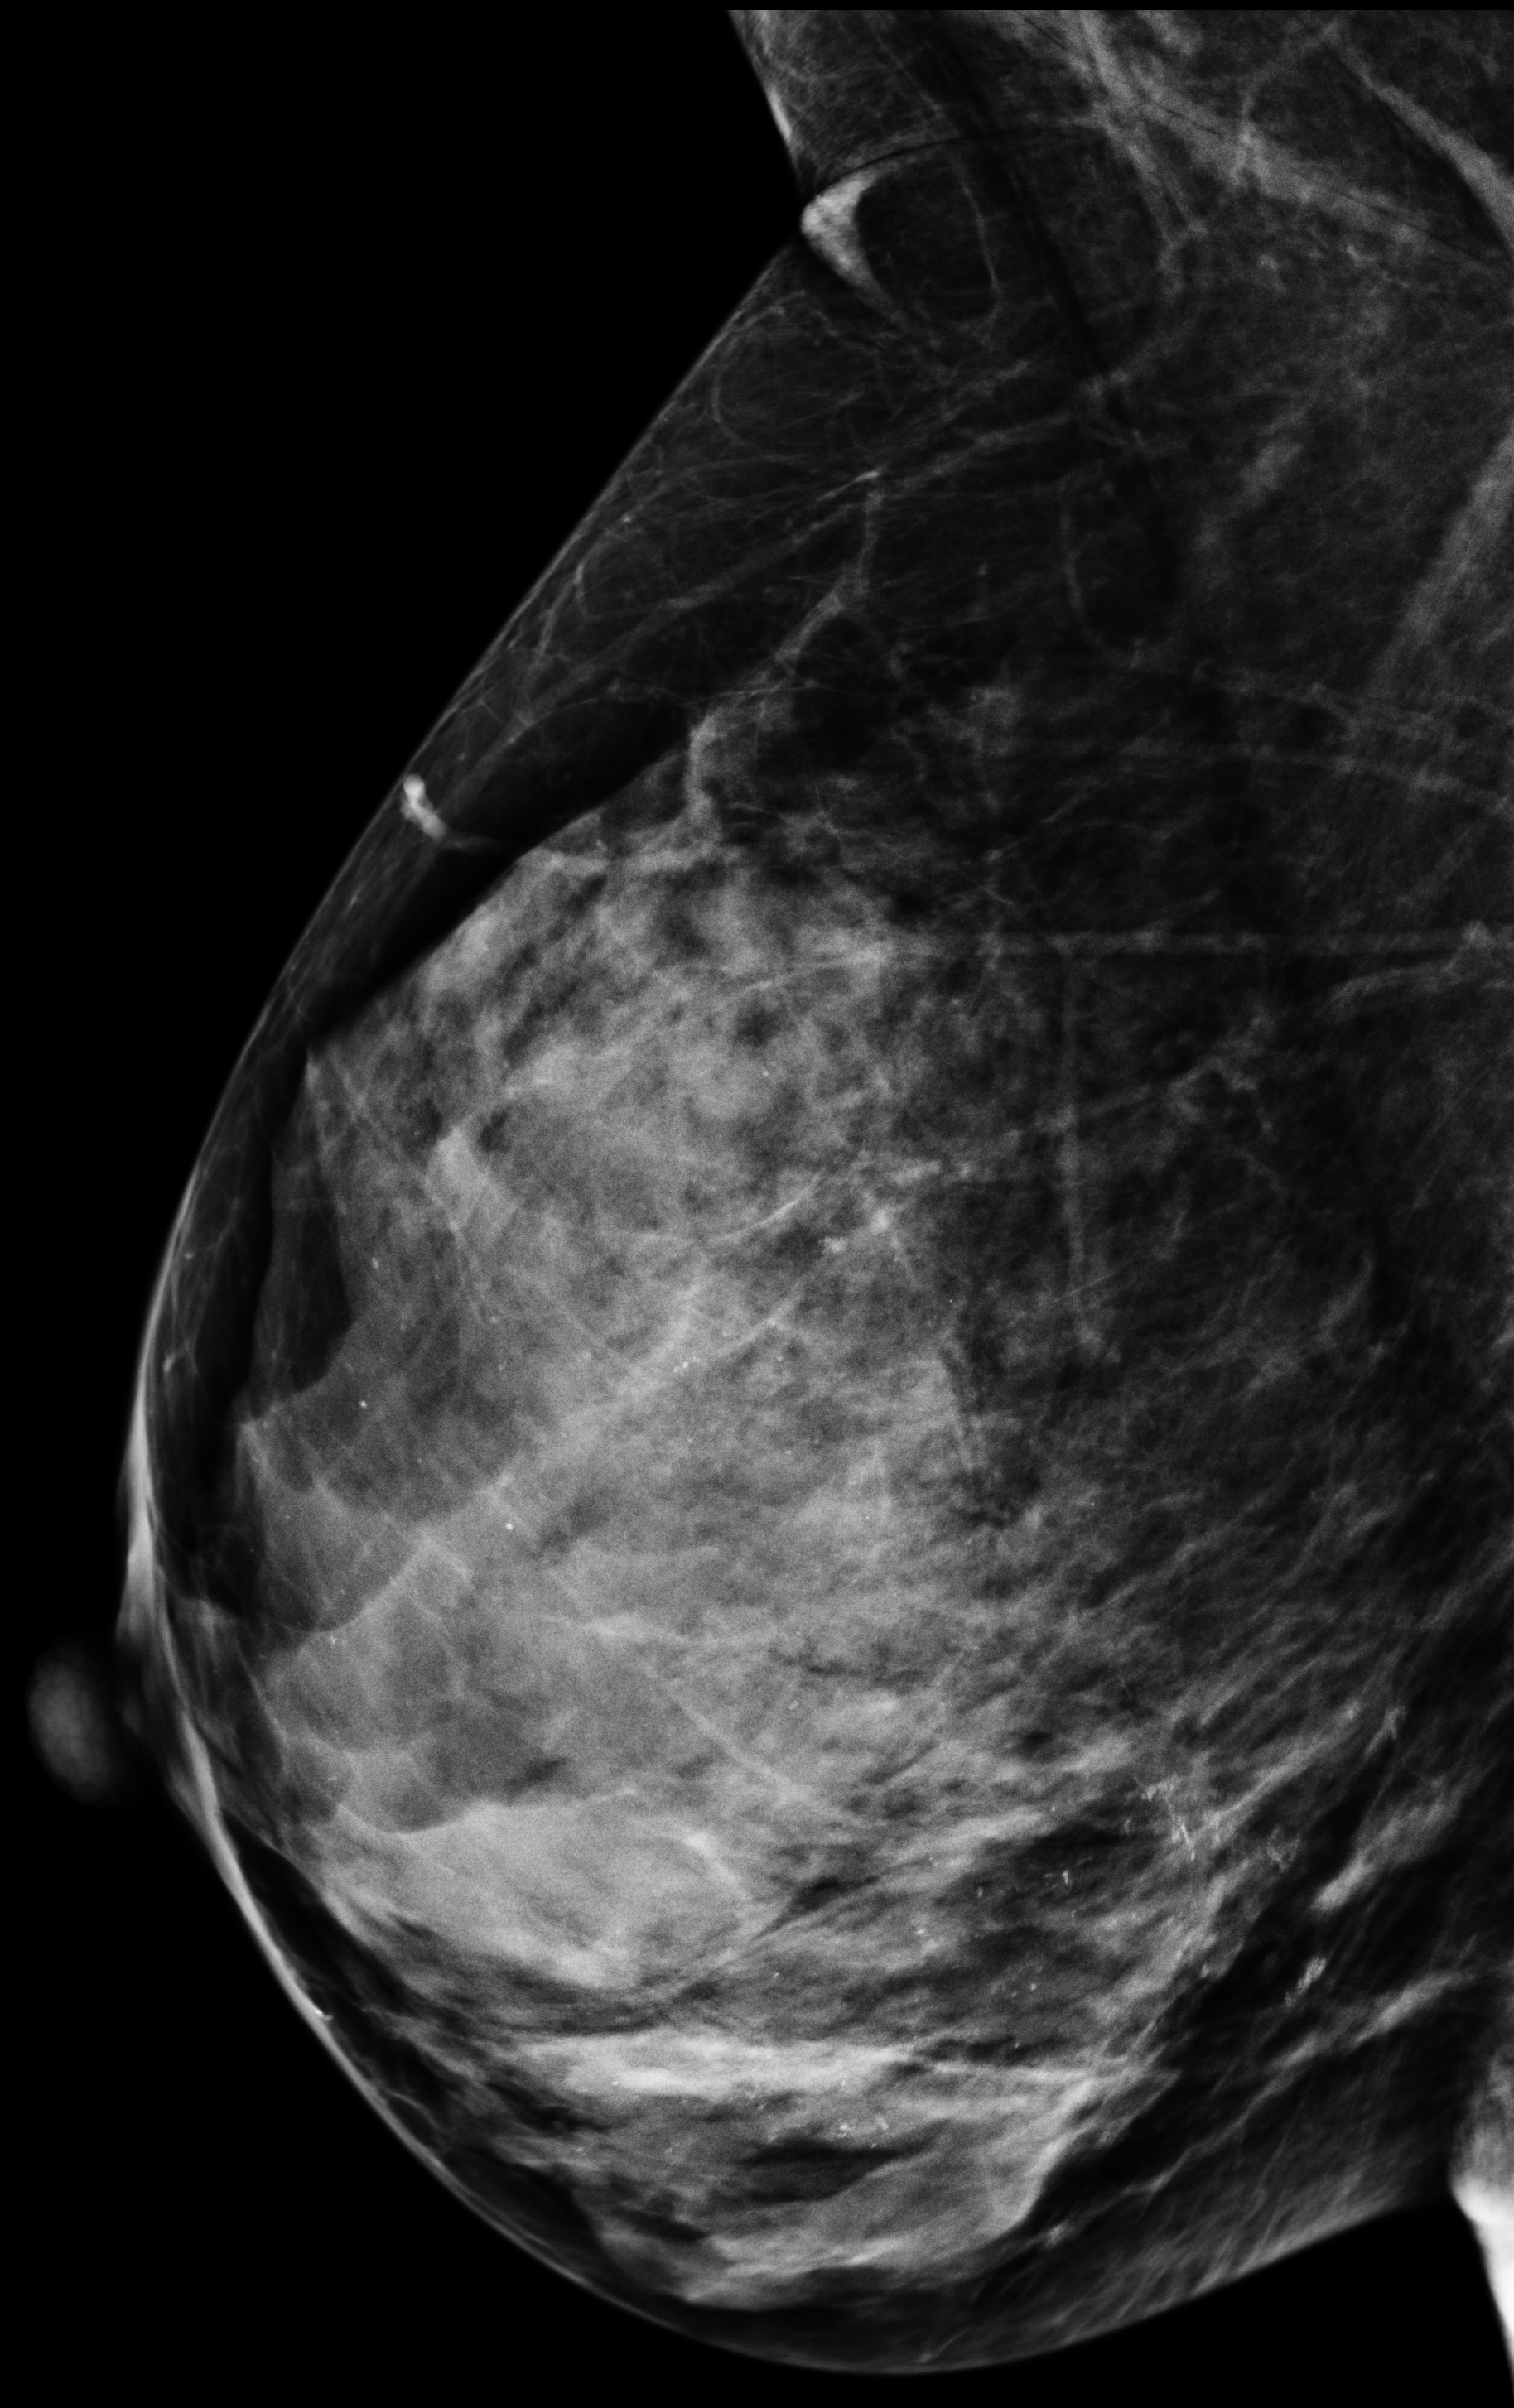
Mammogram of the right breast, mediolateral oblique view.
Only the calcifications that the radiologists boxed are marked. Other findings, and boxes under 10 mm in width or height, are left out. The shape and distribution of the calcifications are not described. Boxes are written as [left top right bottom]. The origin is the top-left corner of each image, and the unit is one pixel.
In image 1, two boxes mark microcalcifications, at [585 1847 1074 2209] and [1135 1740 1305 1893].
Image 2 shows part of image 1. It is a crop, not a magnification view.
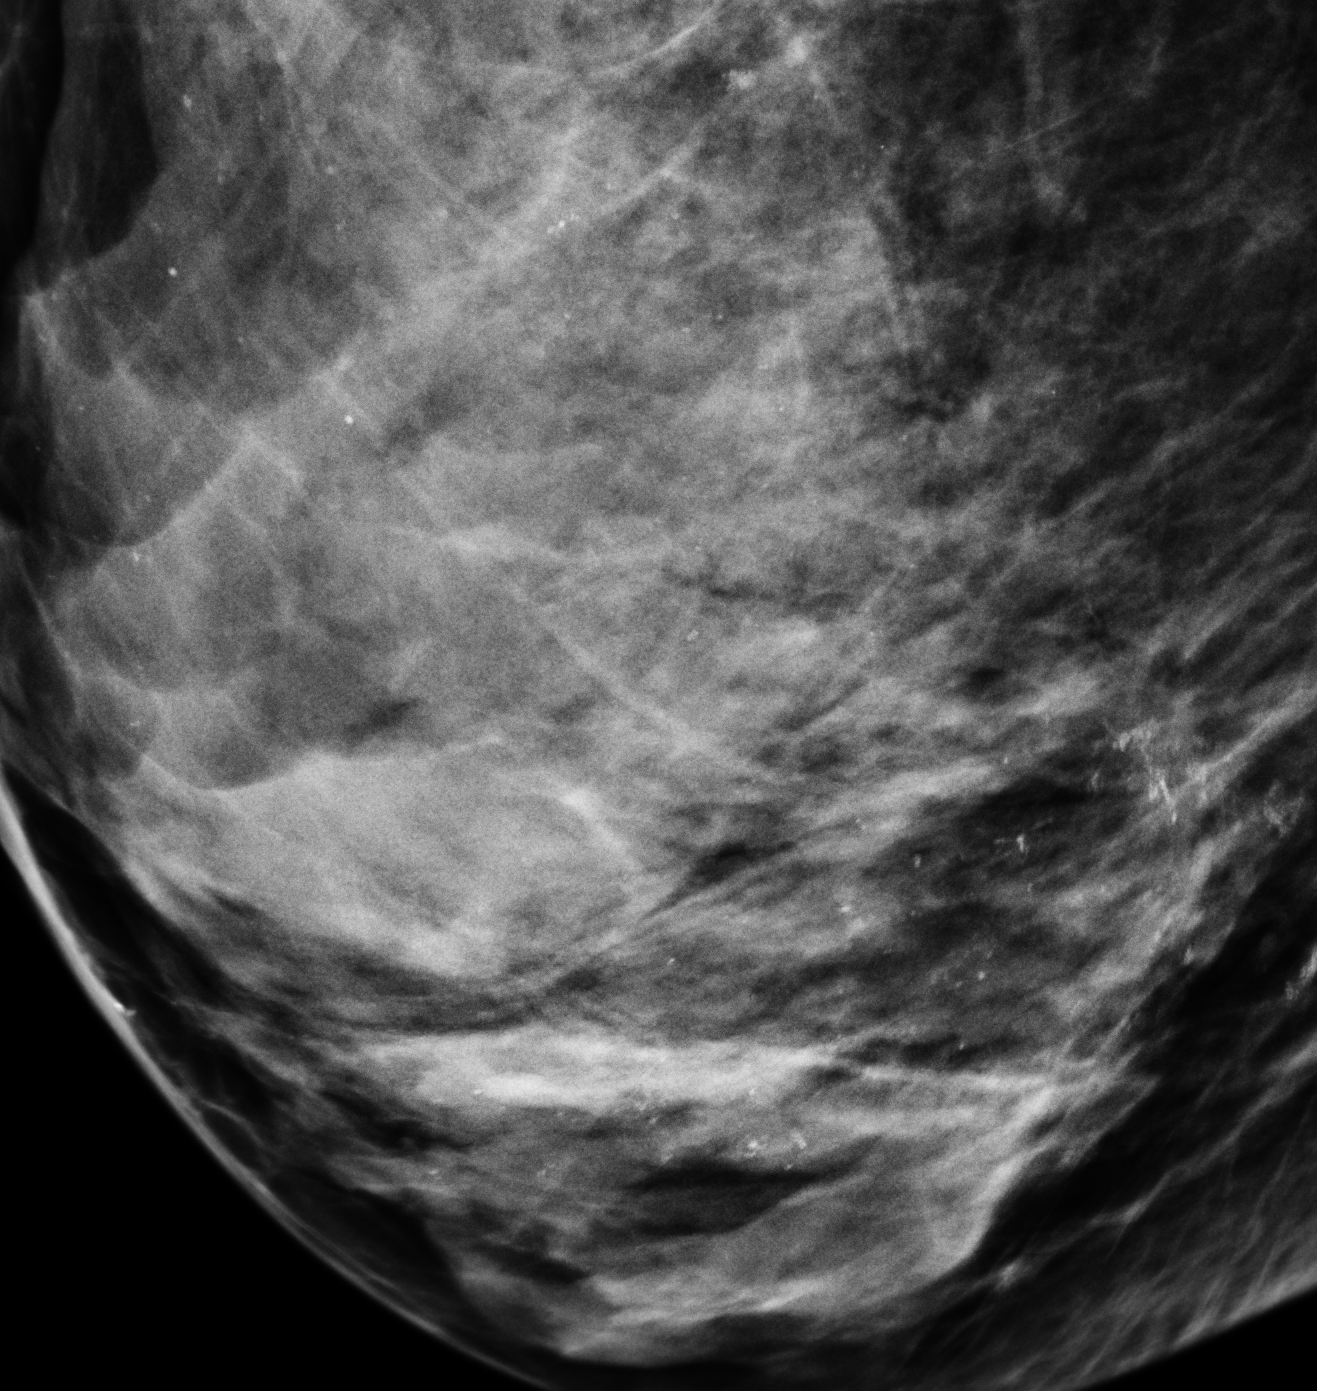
In image 2, two boxes mark microcalcifications, at [440 807 1031 1244] and [1105 677 1310 862].